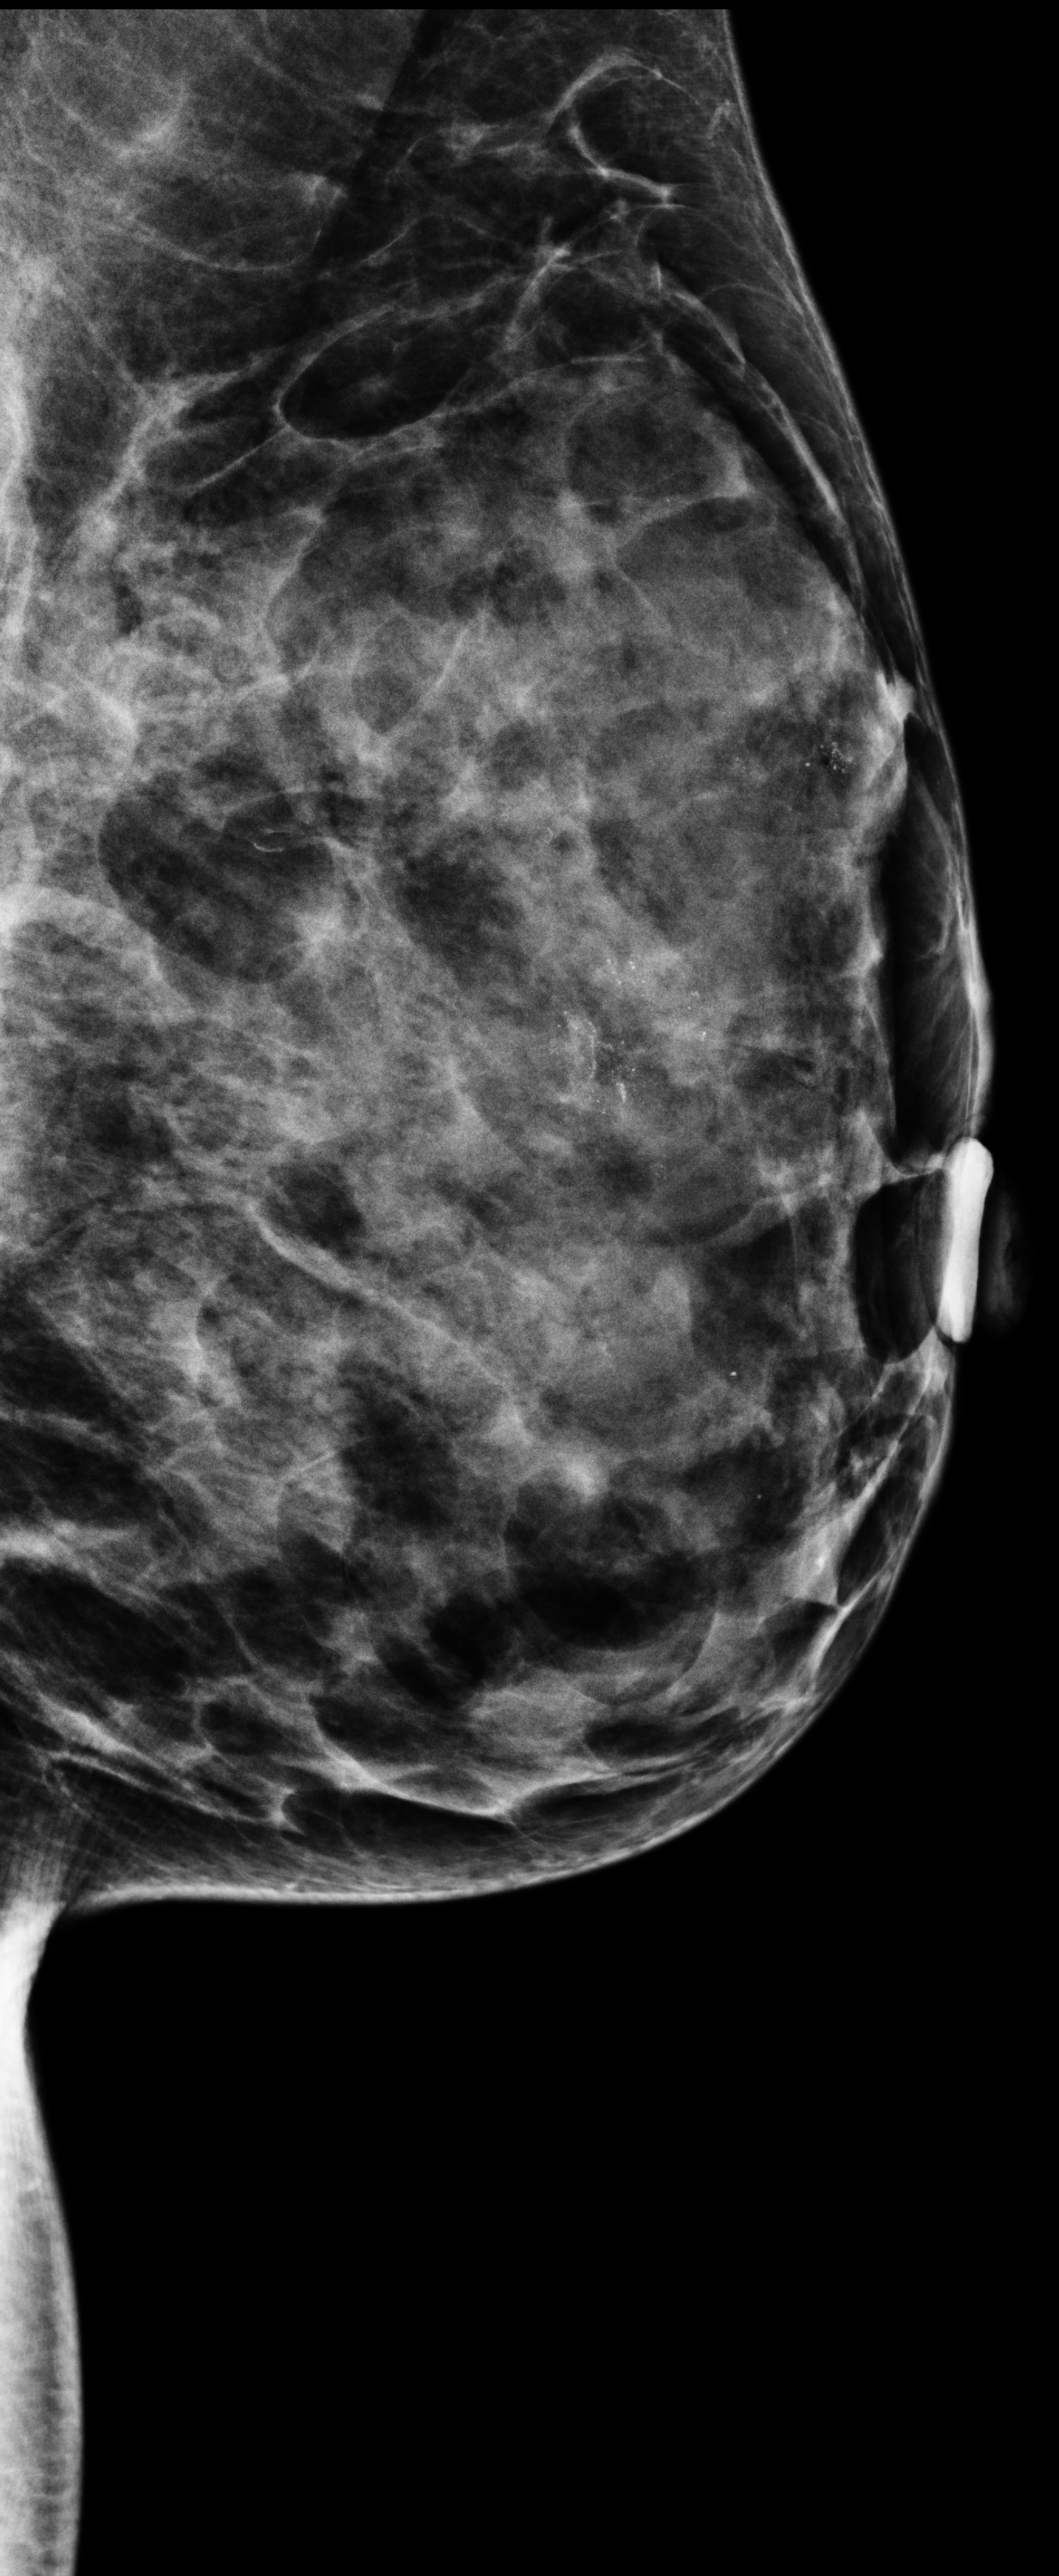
This is the mediolateral oblique (MLO) view of the left breast.
The image comes from a Hologic system.
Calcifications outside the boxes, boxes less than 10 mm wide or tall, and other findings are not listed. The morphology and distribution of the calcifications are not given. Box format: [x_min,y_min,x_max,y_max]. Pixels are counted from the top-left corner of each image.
Marked in image 1: calcifications, at [567,938,733,1137].
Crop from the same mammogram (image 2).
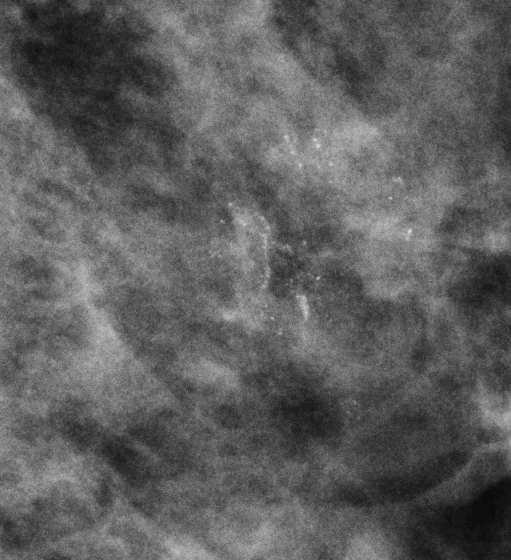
In image 2, one box marks calcifications, at [232,108,447,365].